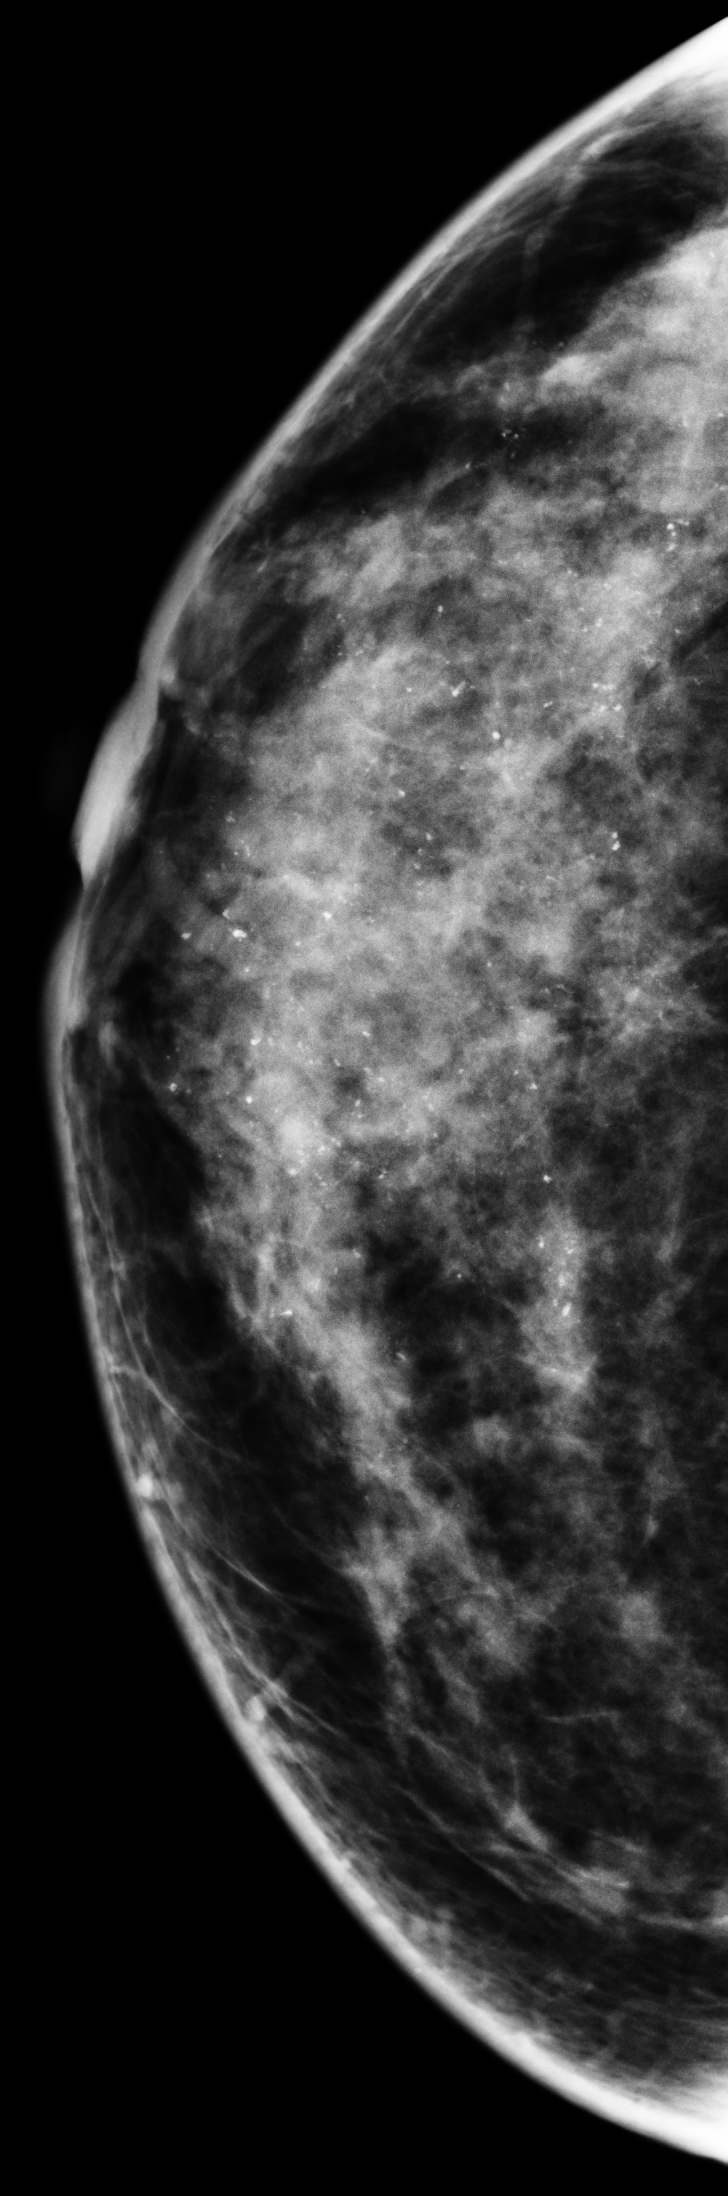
Craniocaudal view, right breast, digital mammogram.
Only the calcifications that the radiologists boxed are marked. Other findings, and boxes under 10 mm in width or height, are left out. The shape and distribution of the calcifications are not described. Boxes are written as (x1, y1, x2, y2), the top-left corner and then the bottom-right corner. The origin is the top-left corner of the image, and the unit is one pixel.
Marked microcalcifications: (134, 341, 728, 1522)